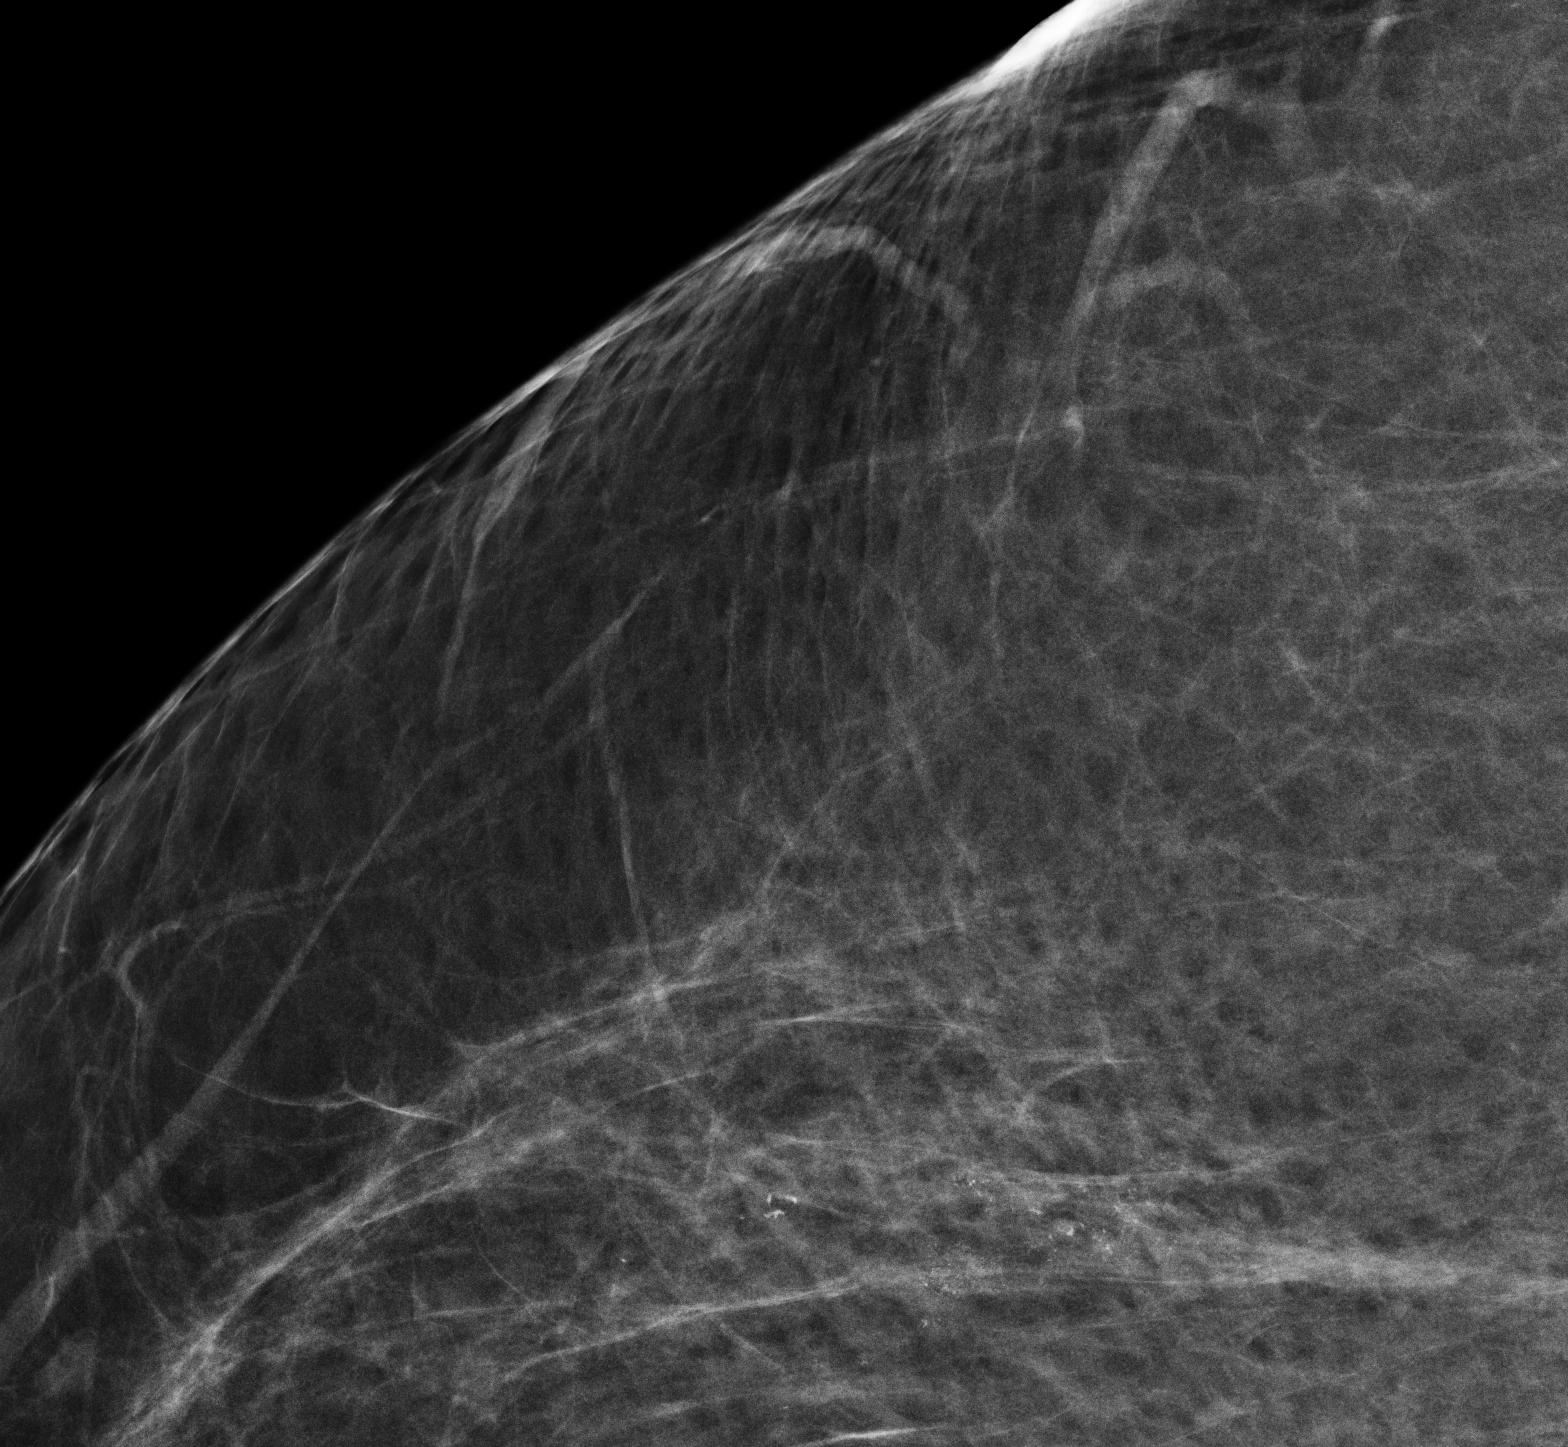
Close-up crop from a mammogram.
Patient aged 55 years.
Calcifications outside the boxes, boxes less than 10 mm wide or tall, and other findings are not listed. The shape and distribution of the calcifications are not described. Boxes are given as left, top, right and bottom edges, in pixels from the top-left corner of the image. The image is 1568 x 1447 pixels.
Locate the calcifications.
The radiologists marked calcifications: (left=721, top=1153, right=1138, bottom=1308).